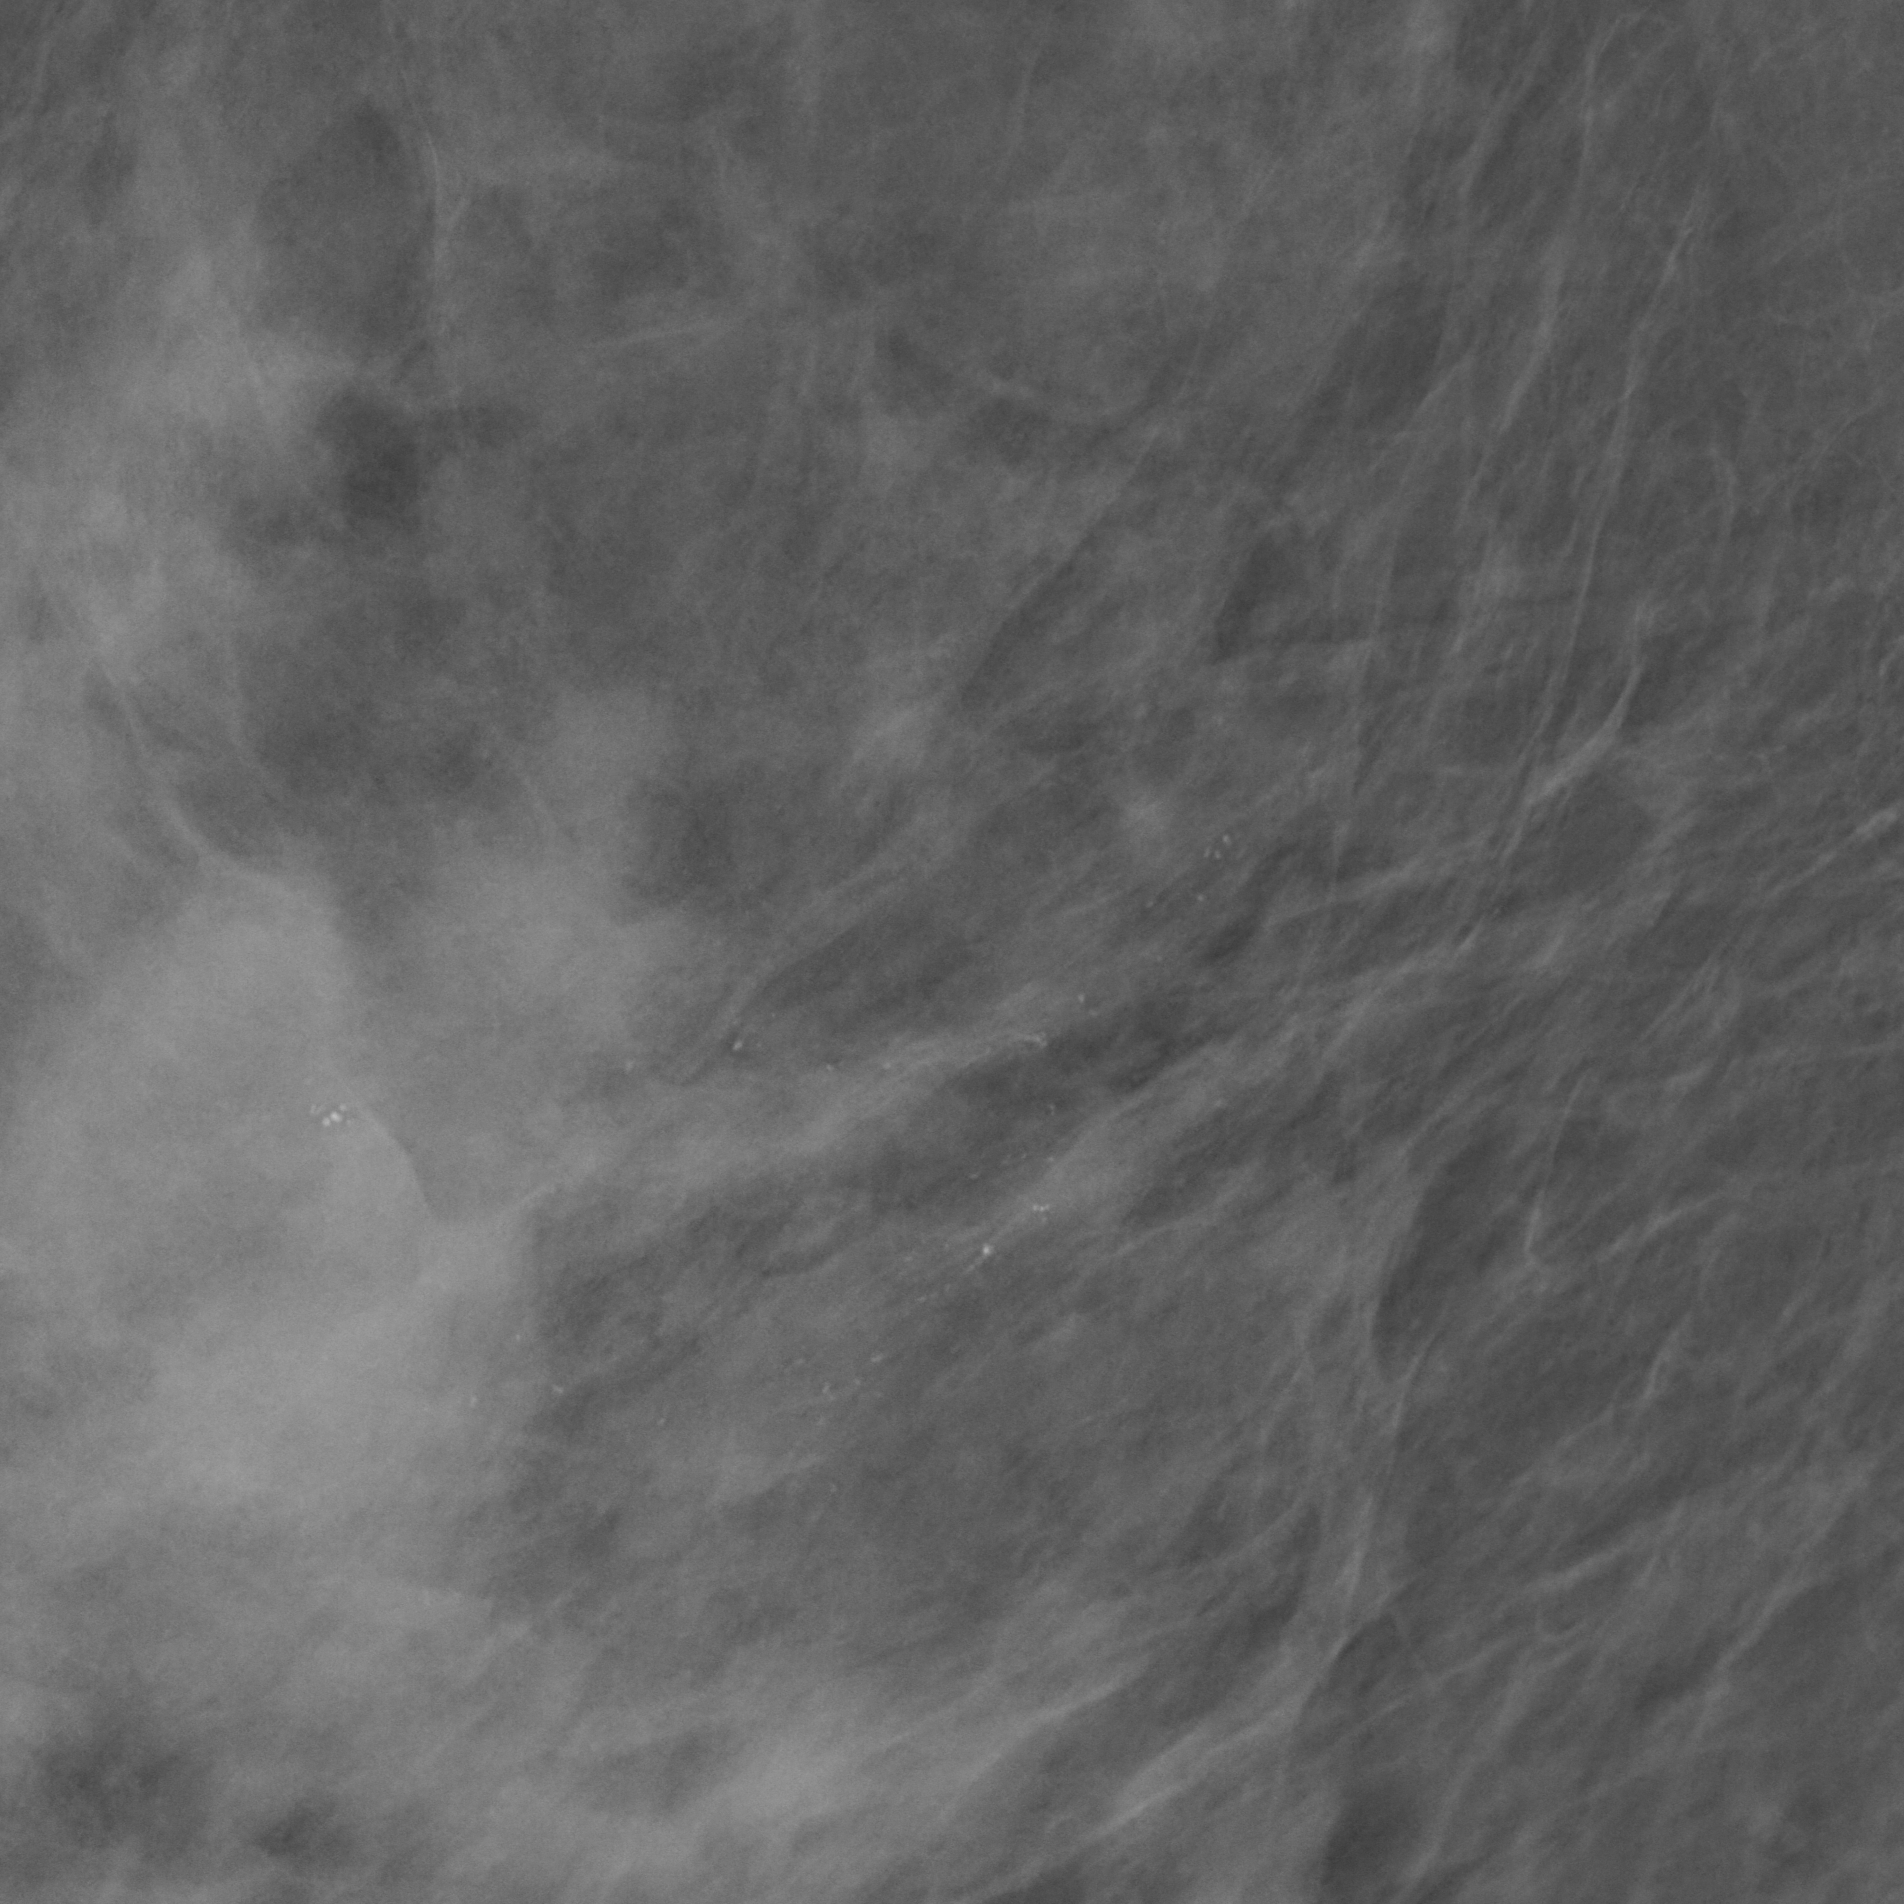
Cropped detail of a digital mammogram.
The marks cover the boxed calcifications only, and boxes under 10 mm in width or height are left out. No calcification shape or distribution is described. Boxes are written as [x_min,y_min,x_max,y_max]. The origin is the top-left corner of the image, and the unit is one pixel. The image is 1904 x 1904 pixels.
Marked calcifications: [318,793,1329,1509]